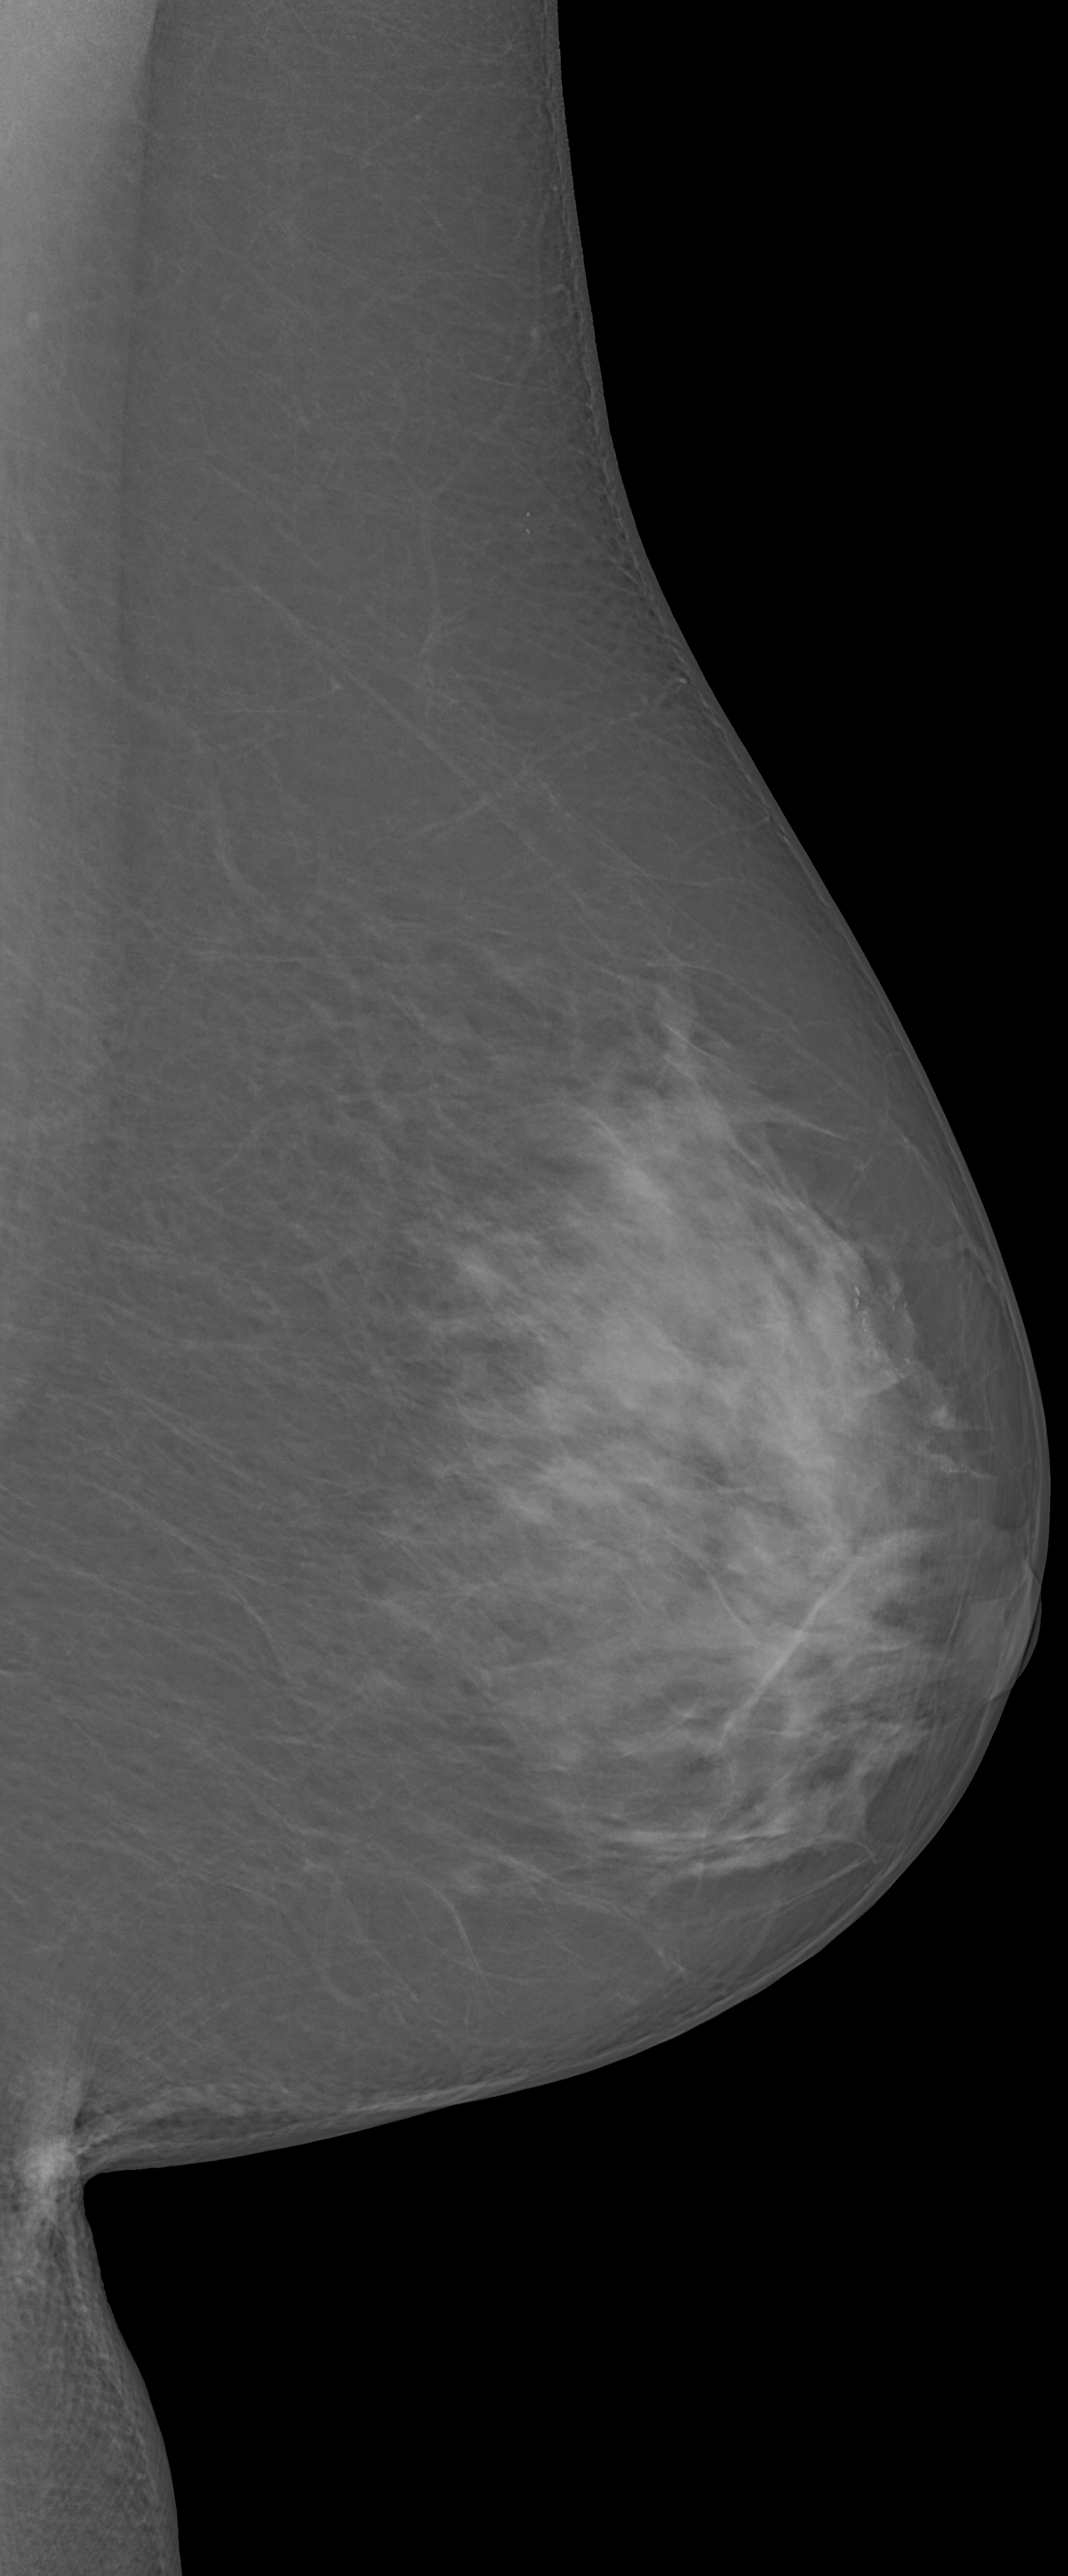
Mediolateral oblique view, left breast, digital mammogram.
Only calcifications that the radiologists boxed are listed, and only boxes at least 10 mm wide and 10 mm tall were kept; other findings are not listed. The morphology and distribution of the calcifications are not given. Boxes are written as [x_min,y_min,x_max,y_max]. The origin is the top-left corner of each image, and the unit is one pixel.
{"image": 1, "finding": "calcifications", "boxes": [[823,1272,1005,1497]]}
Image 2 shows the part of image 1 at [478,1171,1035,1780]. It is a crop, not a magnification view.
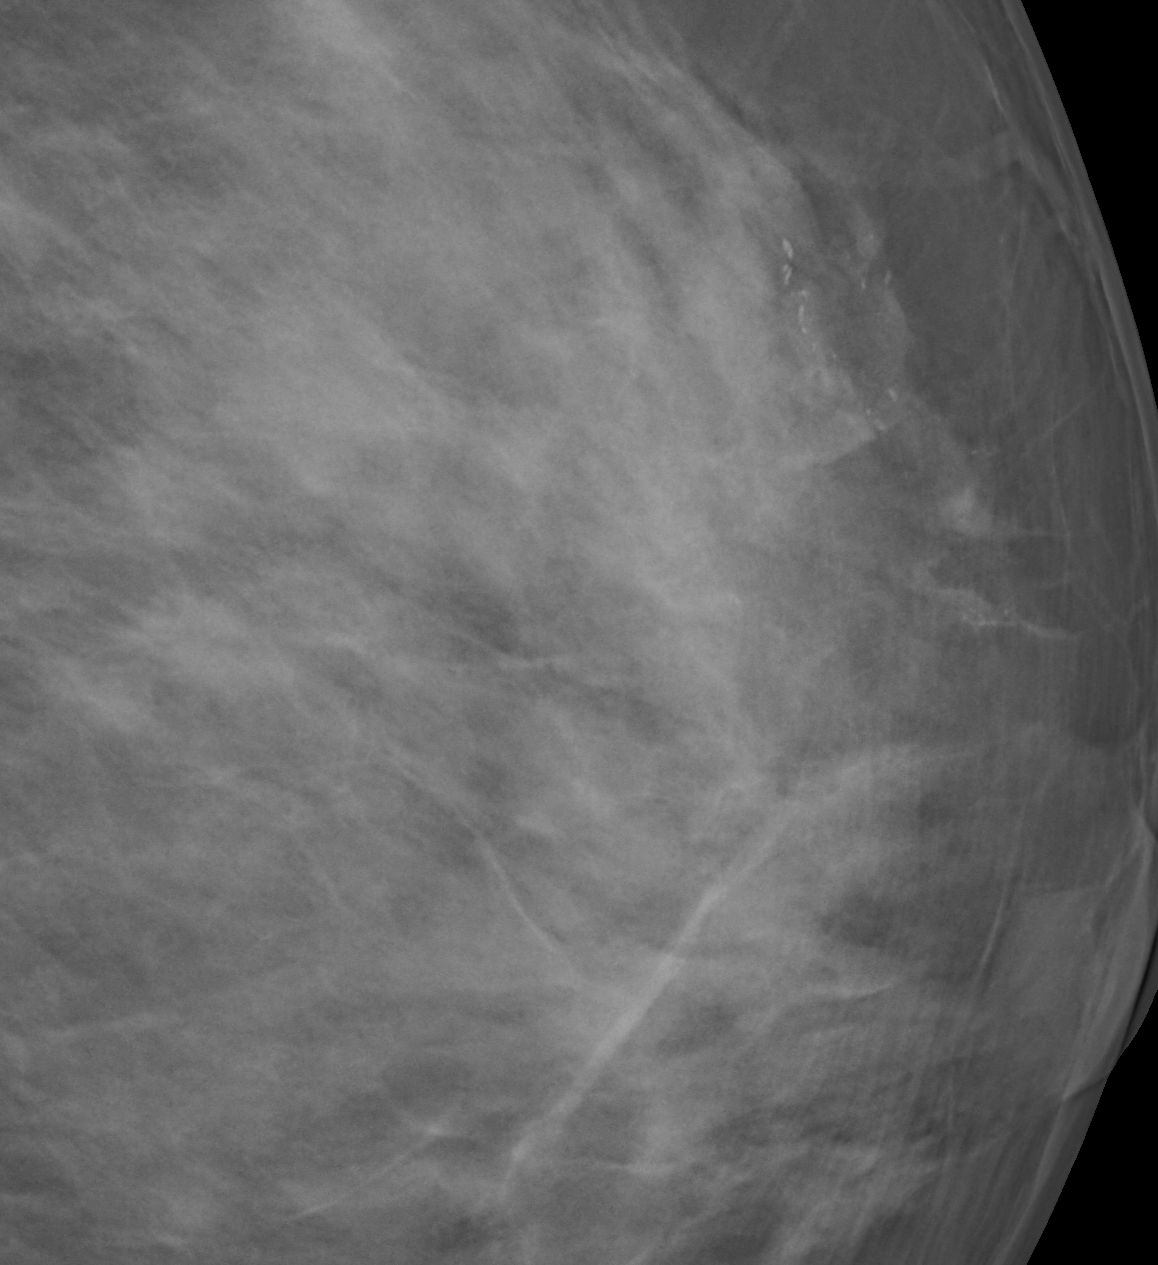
{"image": 2, "finding": "calcifications", "boxes": [[717,210,1096,678]]}